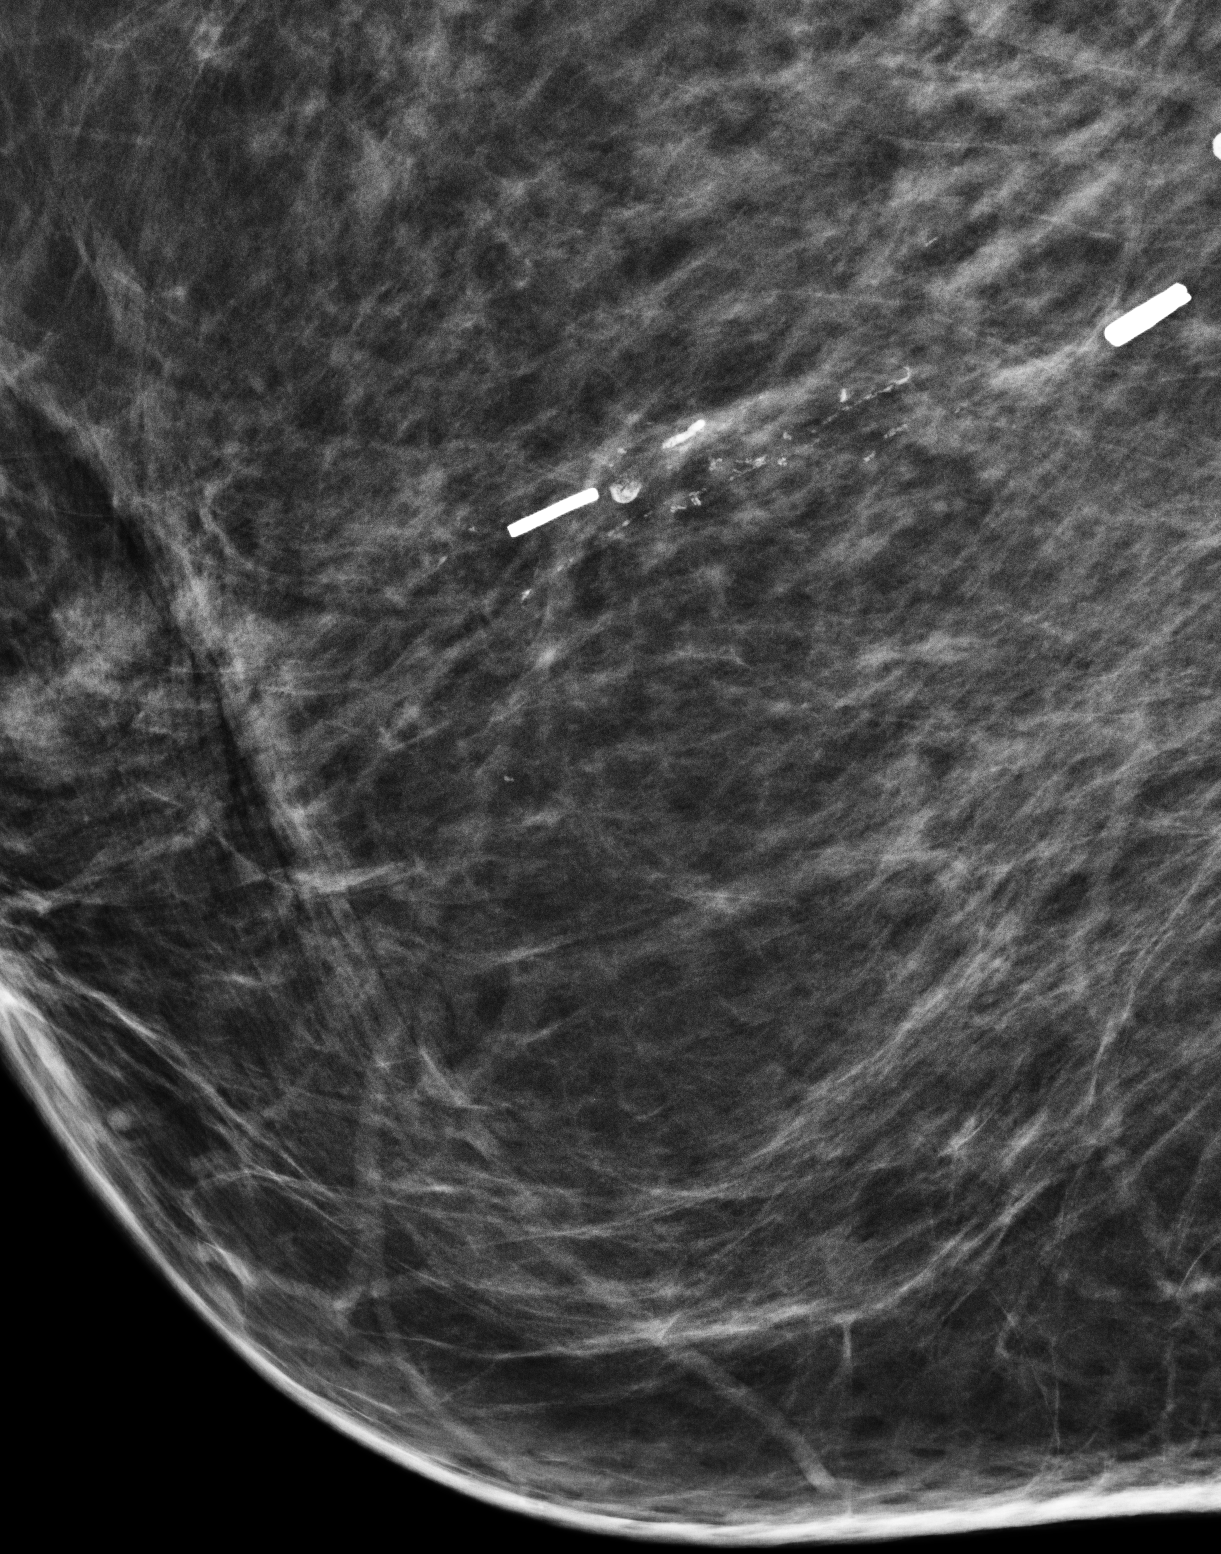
Close-up crop from a mammogram.
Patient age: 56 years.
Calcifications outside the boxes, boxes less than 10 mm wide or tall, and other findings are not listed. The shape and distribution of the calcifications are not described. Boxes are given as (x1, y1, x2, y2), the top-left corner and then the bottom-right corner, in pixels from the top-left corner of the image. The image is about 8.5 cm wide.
Marked: microcalcifications, at (479, 337, 1009, 539).
Size of the box: about 37 x 14 mm (width x height).